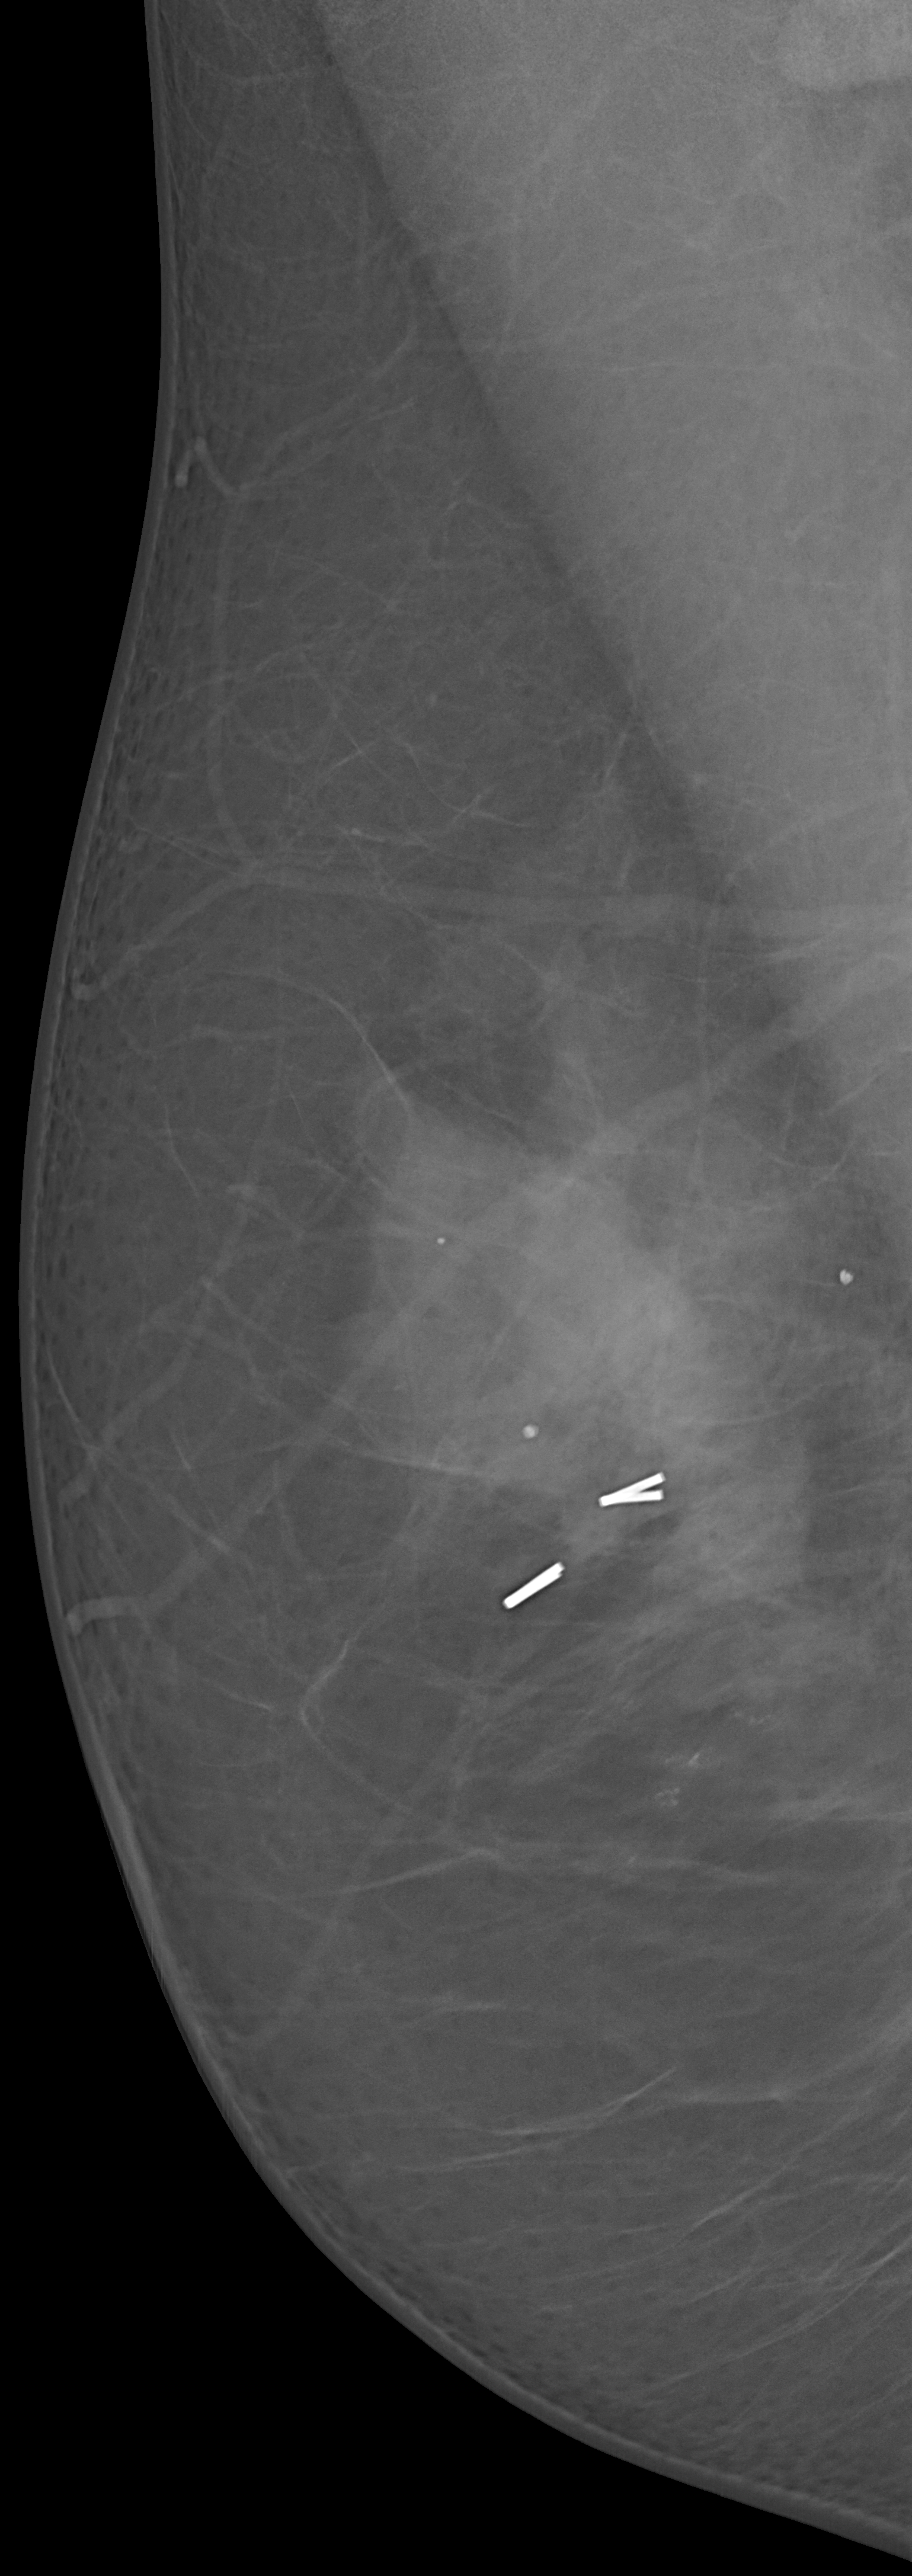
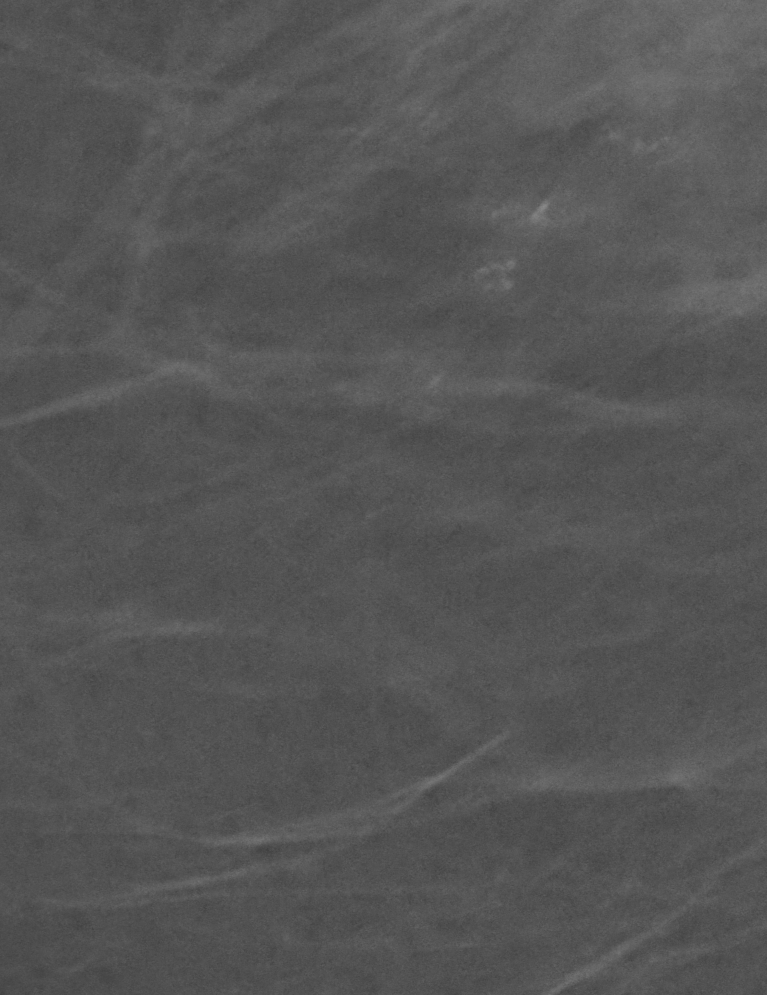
Right MLO mammogram.
Acquired on a Philips unit.
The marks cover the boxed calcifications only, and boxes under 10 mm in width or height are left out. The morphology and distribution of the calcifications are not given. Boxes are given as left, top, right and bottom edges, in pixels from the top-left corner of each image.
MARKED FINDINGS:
Marked in image 1: calcifications, at {"left": 577, "top": 1691, "right": 788, "bottom": 1896}.
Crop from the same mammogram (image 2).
In image 2, the box around the marked calcifications lies at {"left": 342, "top": 96, "right": 699, "bottom": 442}.